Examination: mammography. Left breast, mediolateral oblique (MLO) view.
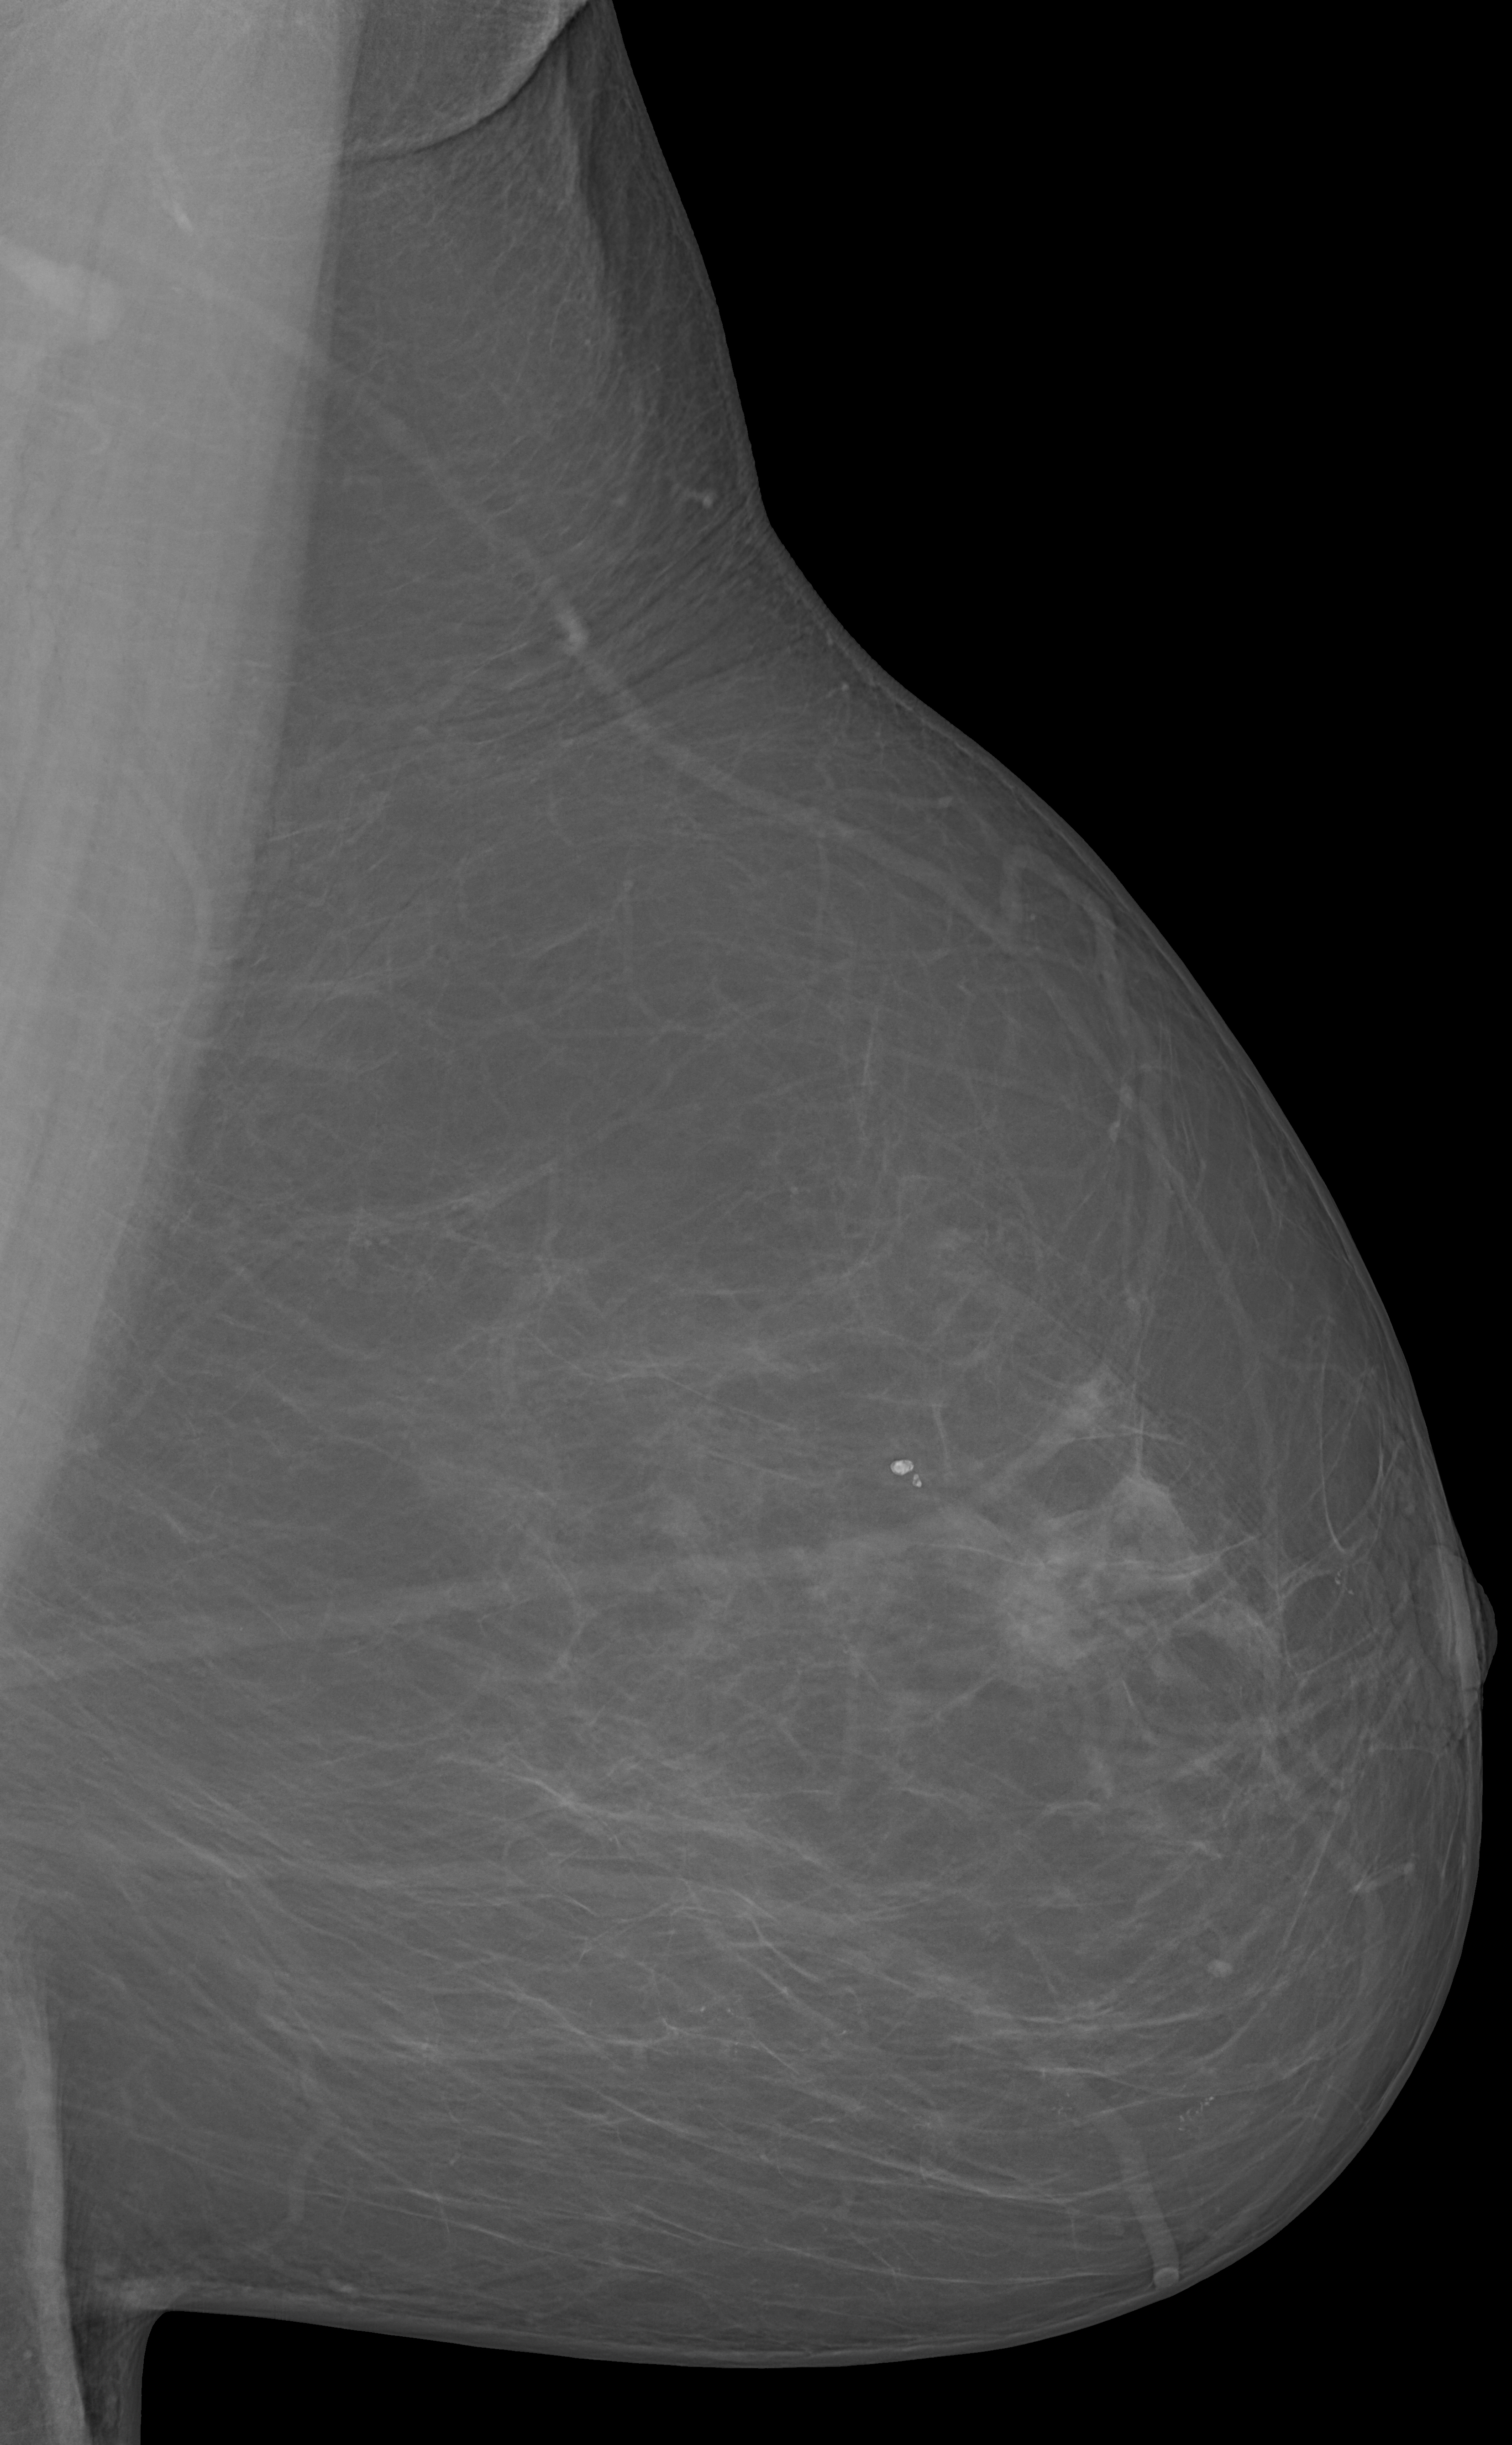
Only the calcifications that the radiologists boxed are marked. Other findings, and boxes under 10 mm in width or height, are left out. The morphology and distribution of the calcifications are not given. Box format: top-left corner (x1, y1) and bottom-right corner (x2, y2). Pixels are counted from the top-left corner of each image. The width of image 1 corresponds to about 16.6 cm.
Marked calcifications in image 1: (x1=445, y1=1990, x2=1255, y2=2215)
Box size (width x height): about 89 x 25 mm
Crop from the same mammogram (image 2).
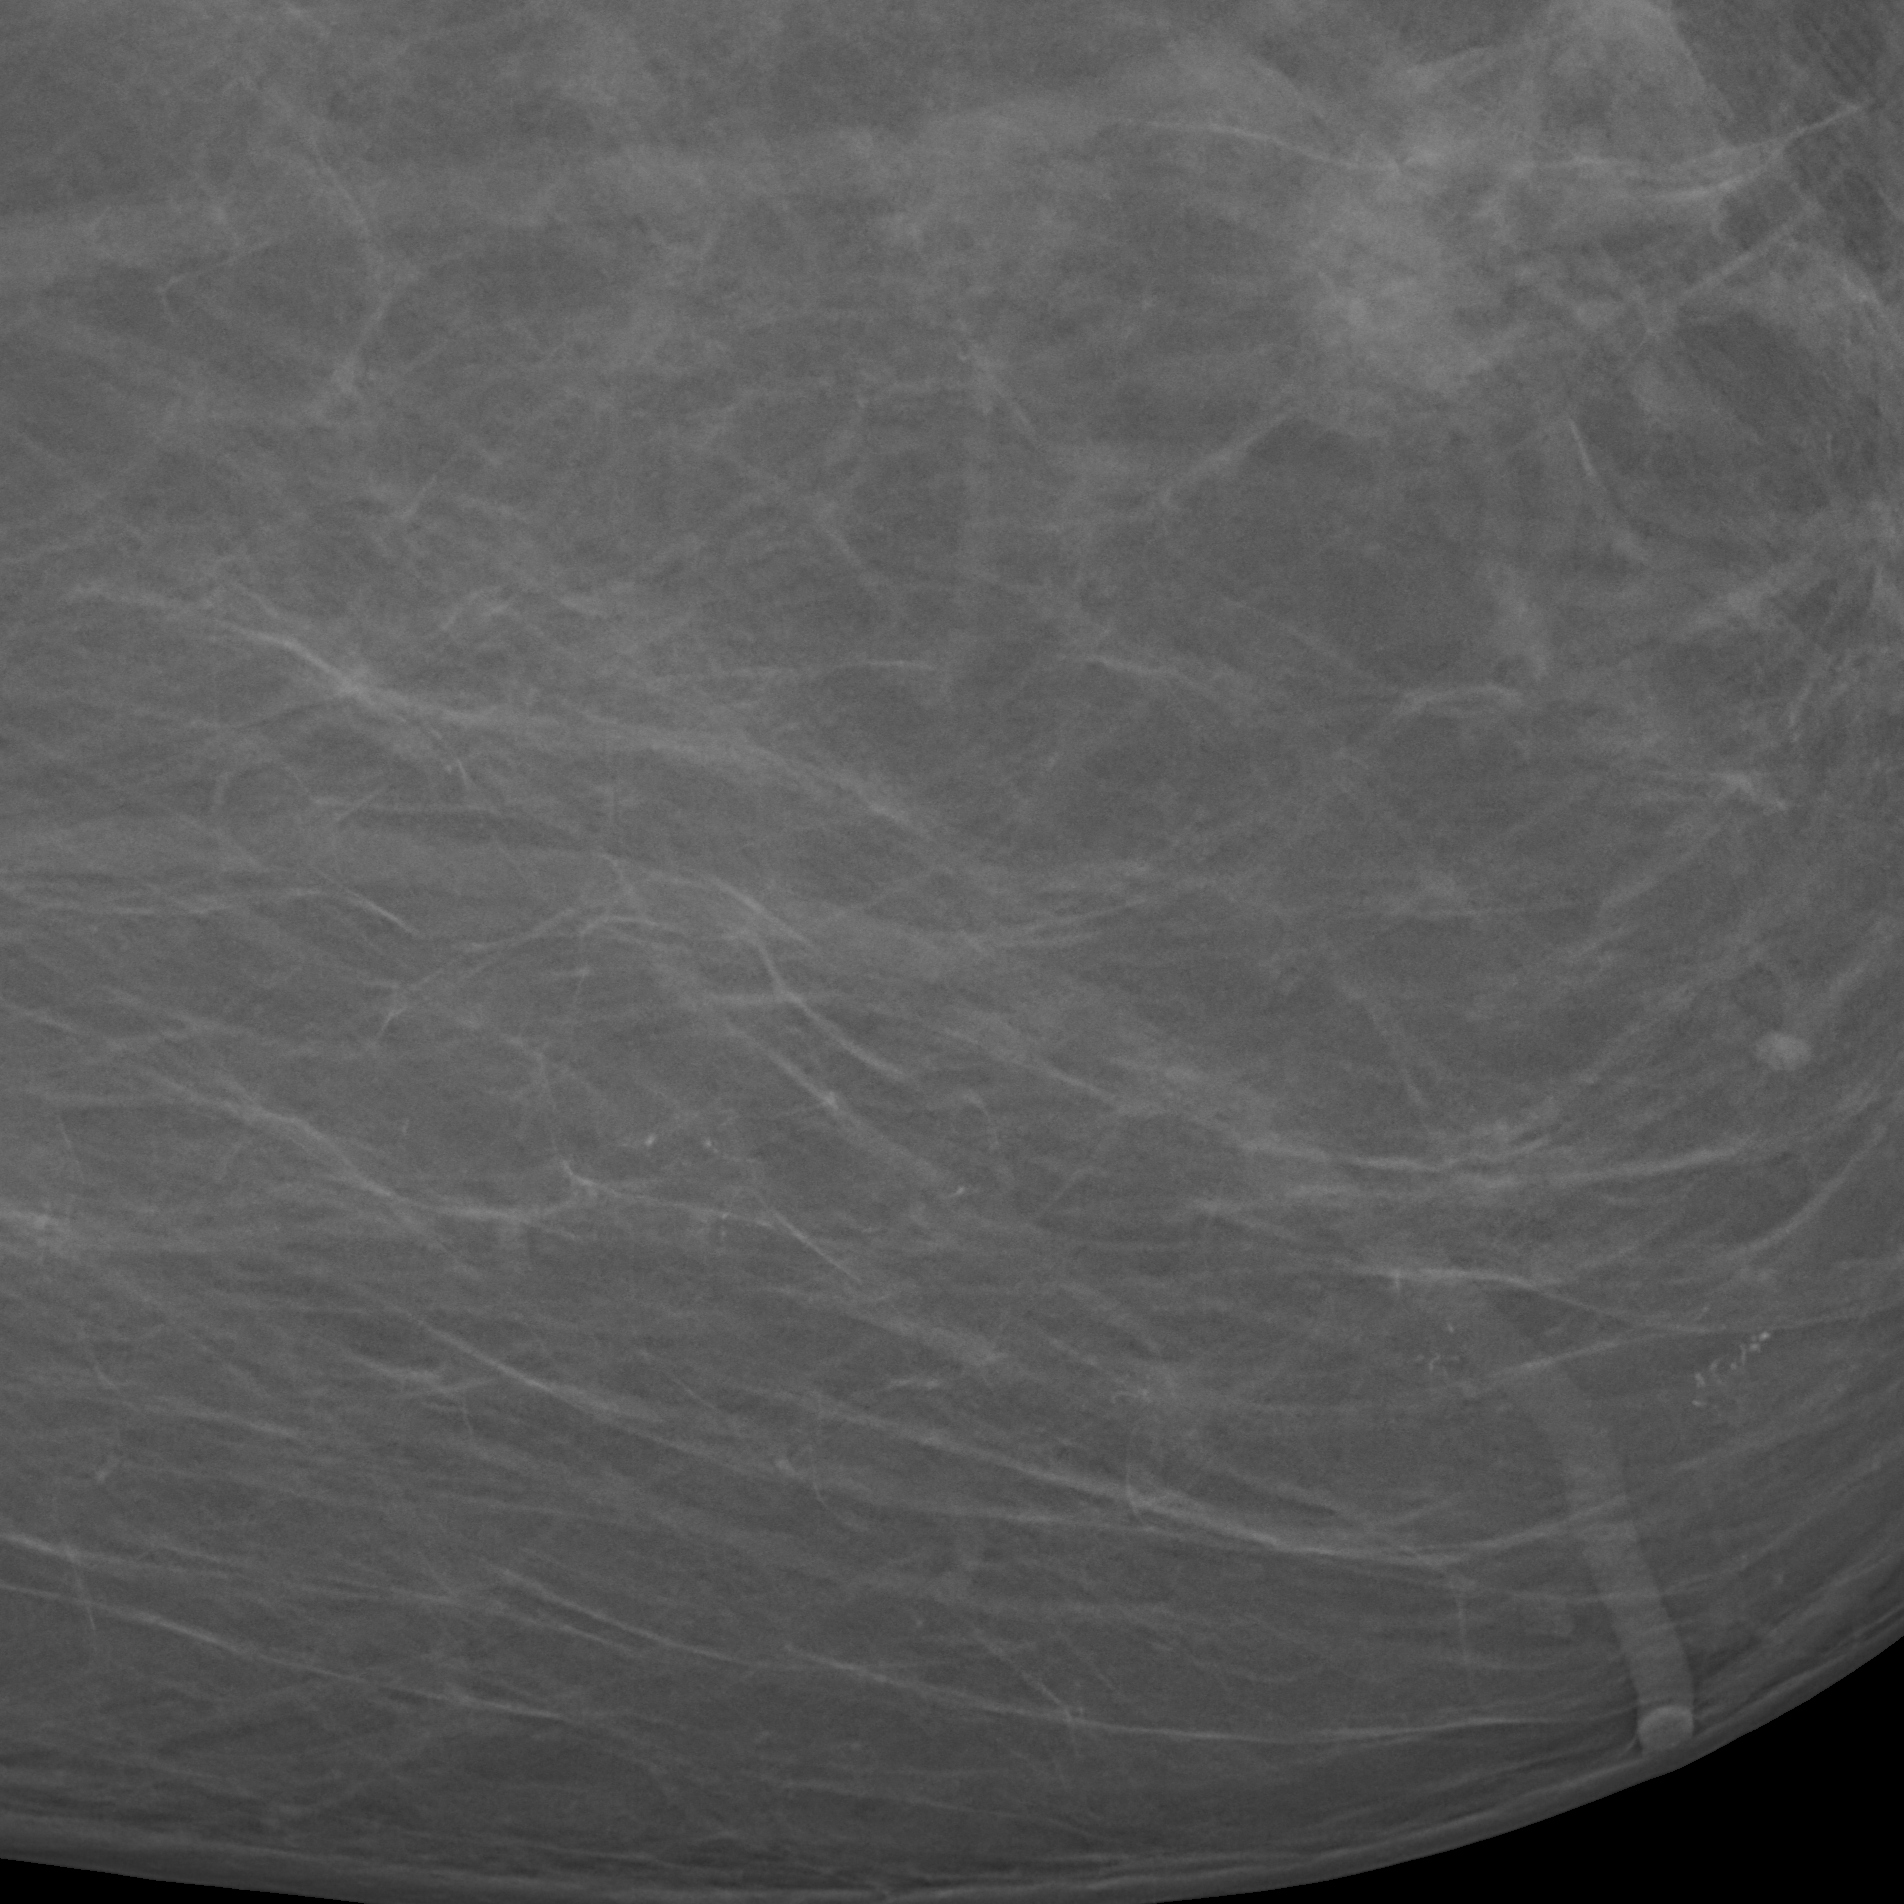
Marked calcifications in image 2: (x1=85, y1=1099, x2=1861, y2=1591)